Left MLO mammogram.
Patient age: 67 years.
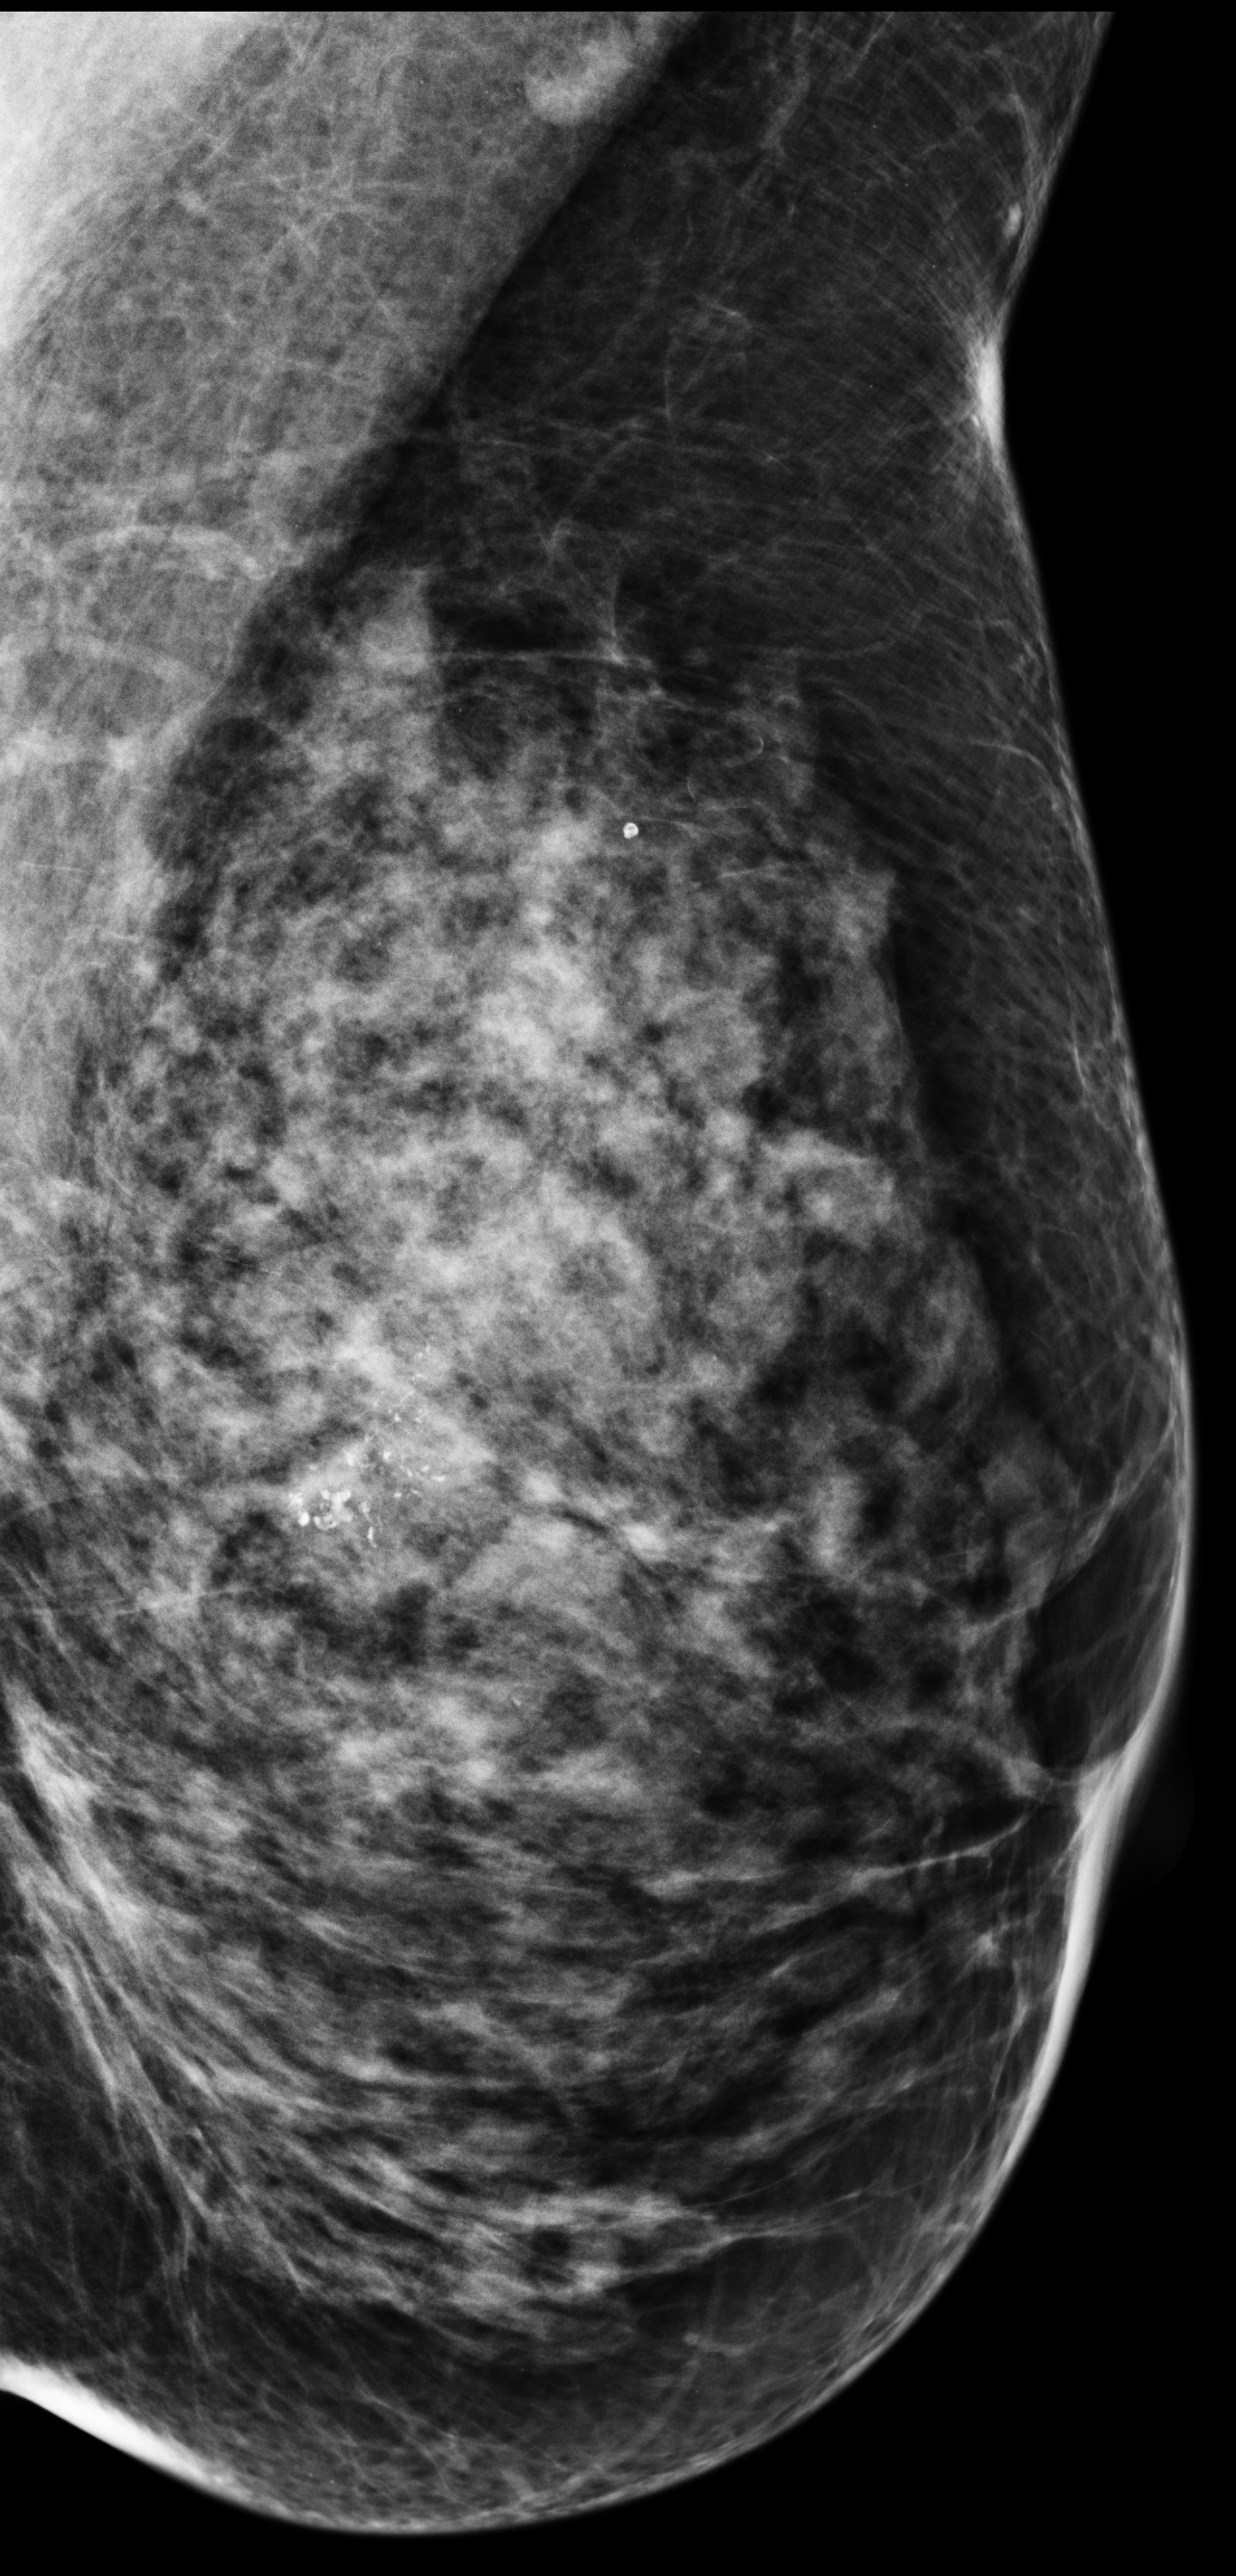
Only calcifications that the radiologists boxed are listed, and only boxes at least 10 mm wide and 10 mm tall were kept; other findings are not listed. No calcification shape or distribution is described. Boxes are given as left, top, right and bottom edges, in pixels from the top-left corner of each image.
Marked in image 1: calcifications, at {"left": 266, "top": 1335, "right": 463, "bottom": 1561}.
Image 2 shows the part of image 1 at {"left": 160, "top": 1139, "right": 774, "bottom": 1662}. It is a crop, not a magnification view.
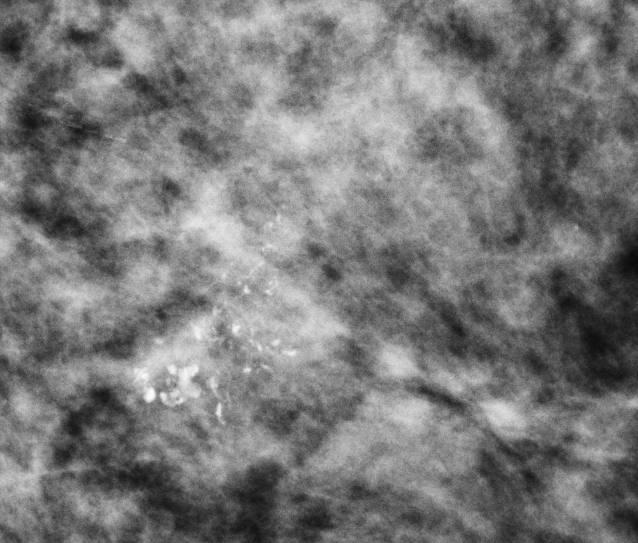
The marked calcifications lie within {"left": 110, "top": 204, "right": 315, "bottom": 439} in image 2.